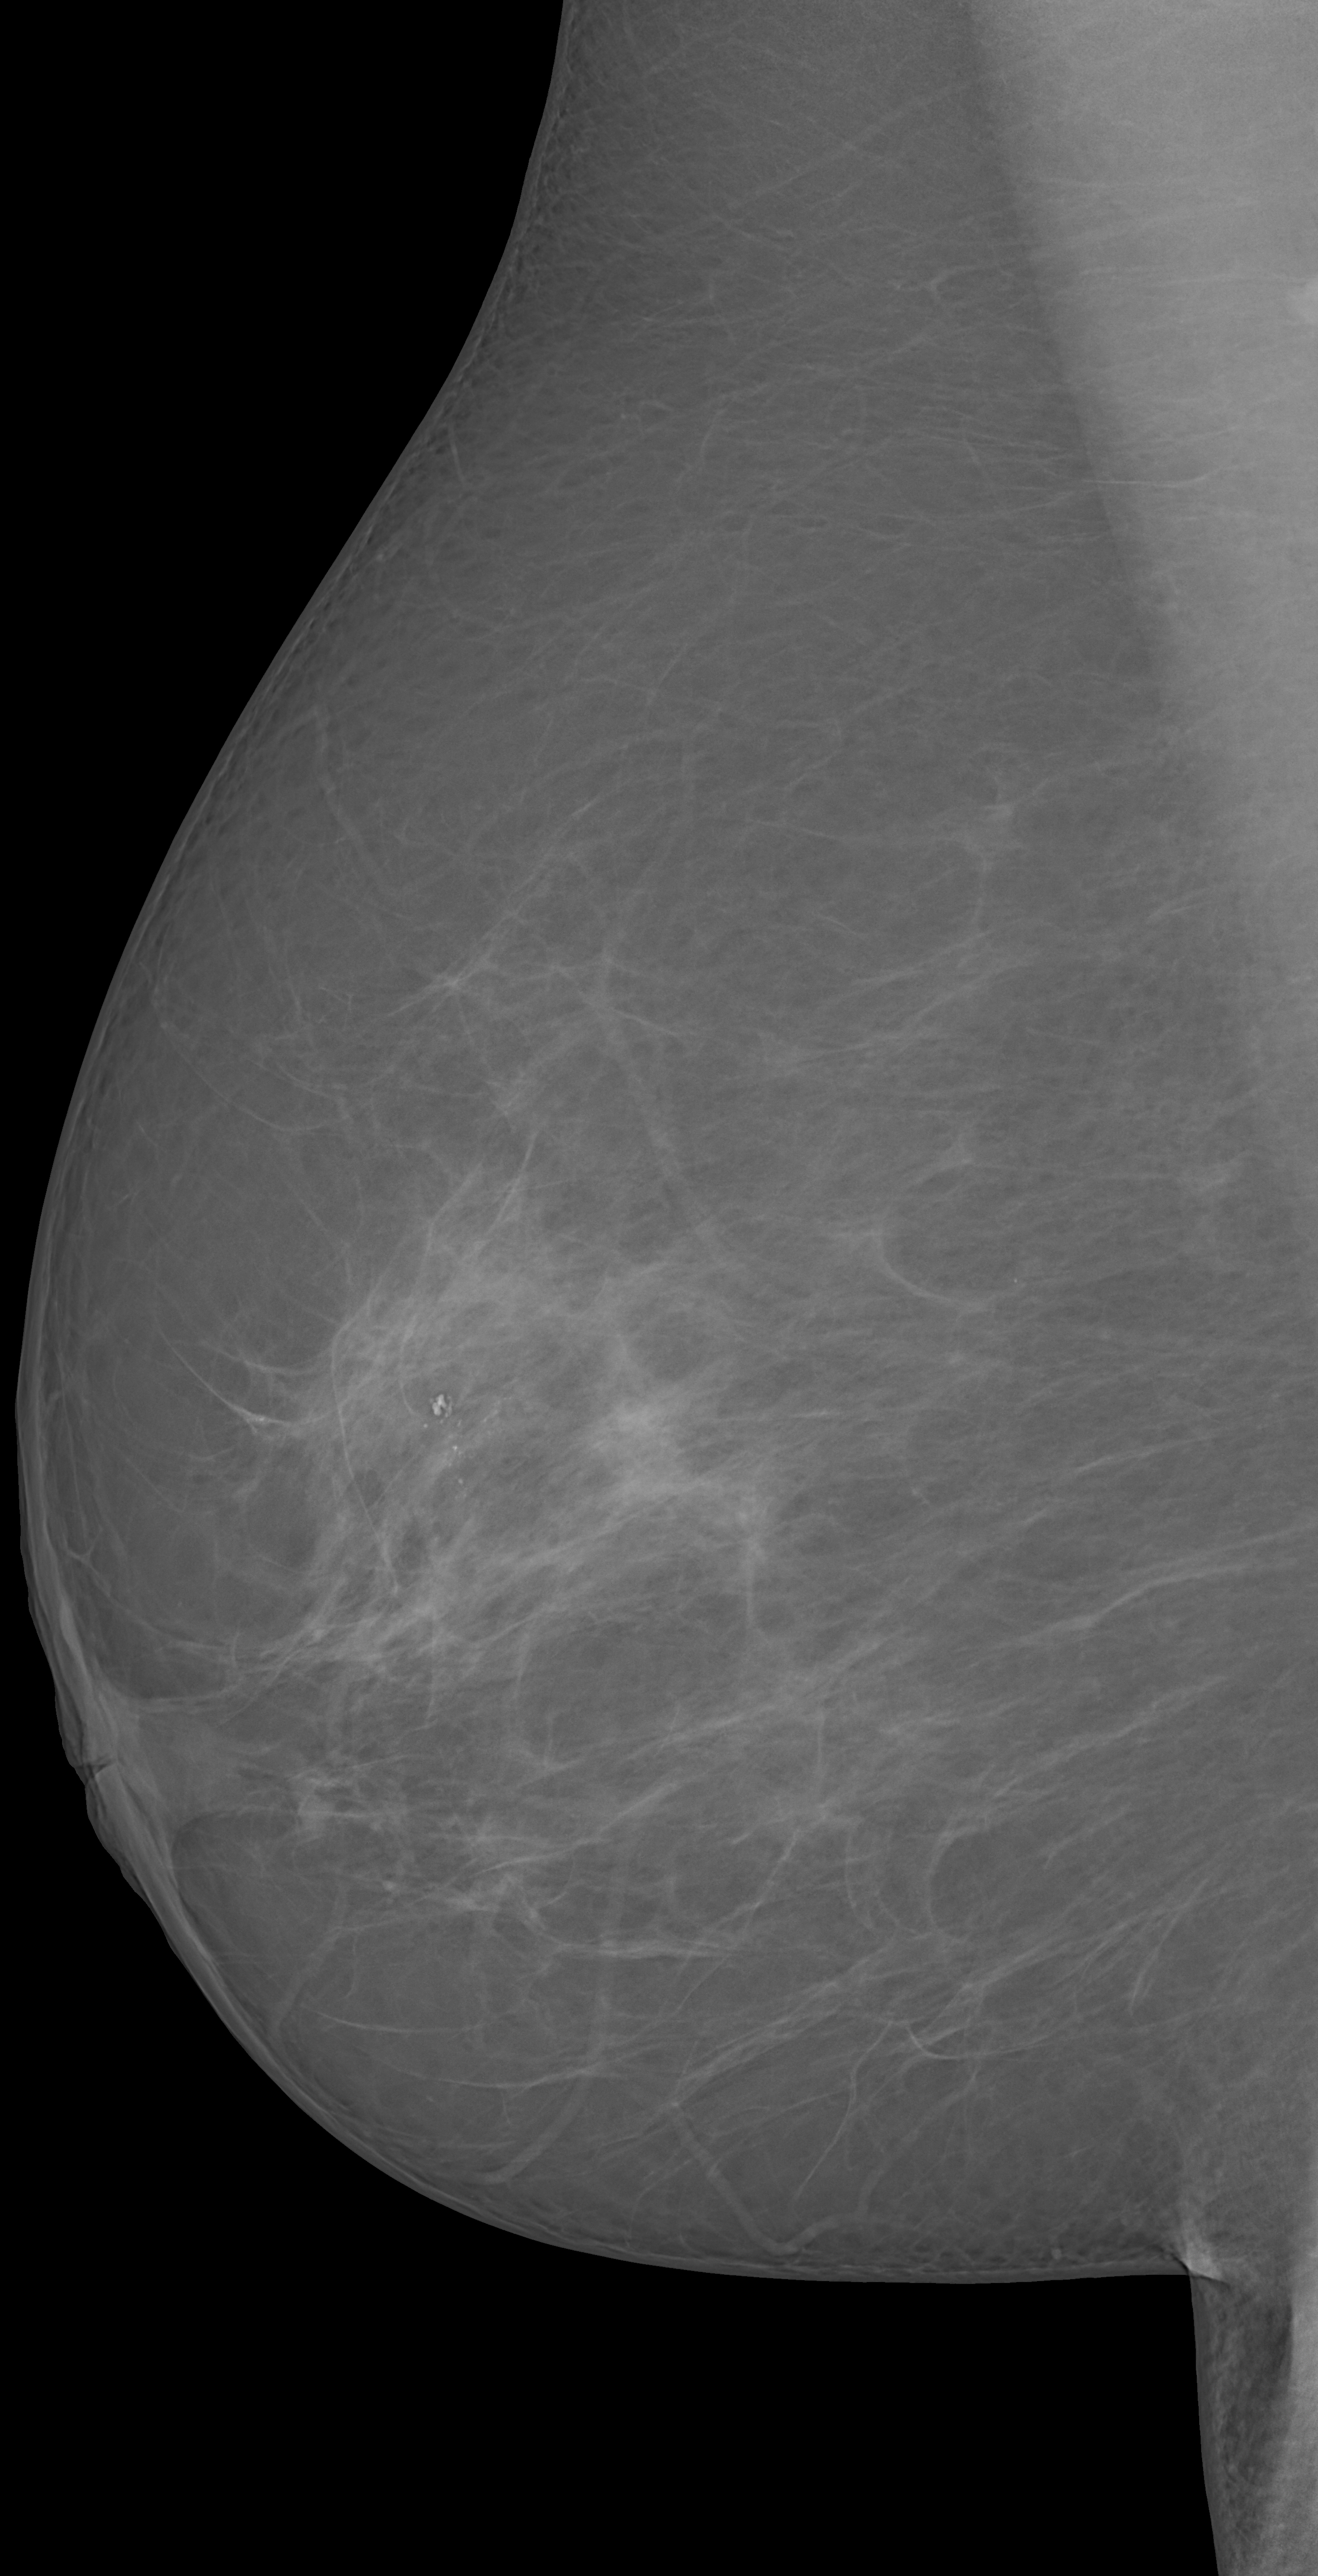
Digital mammography, right breast, mediolateral oblique (MLO) projection.
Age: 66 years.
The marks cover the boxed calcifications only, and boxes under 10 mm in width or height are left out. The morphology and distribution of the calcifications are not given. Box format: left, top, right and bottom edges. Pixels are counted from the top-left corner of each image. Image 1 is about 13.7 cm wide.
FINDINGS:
Microcalcifications are marked in image 1 (one box): (left=406, top=1389, right=521, bottom=1521).
The box measures about 12 x 14 mm (width x height).
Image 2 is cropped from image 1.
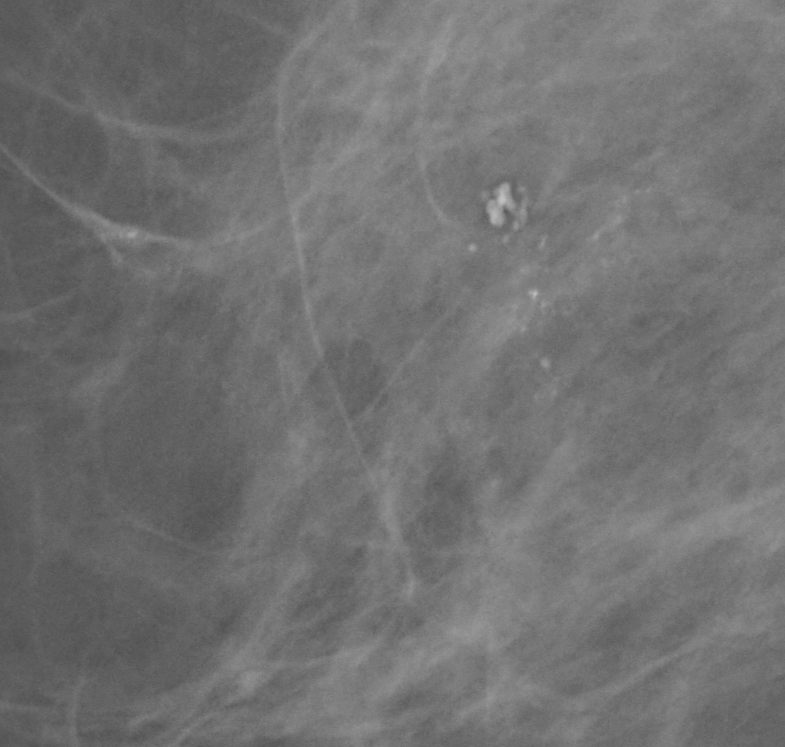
In image 2, the box around the marked calcifications lies at (left=431, top=172, right=671, bottom=445).